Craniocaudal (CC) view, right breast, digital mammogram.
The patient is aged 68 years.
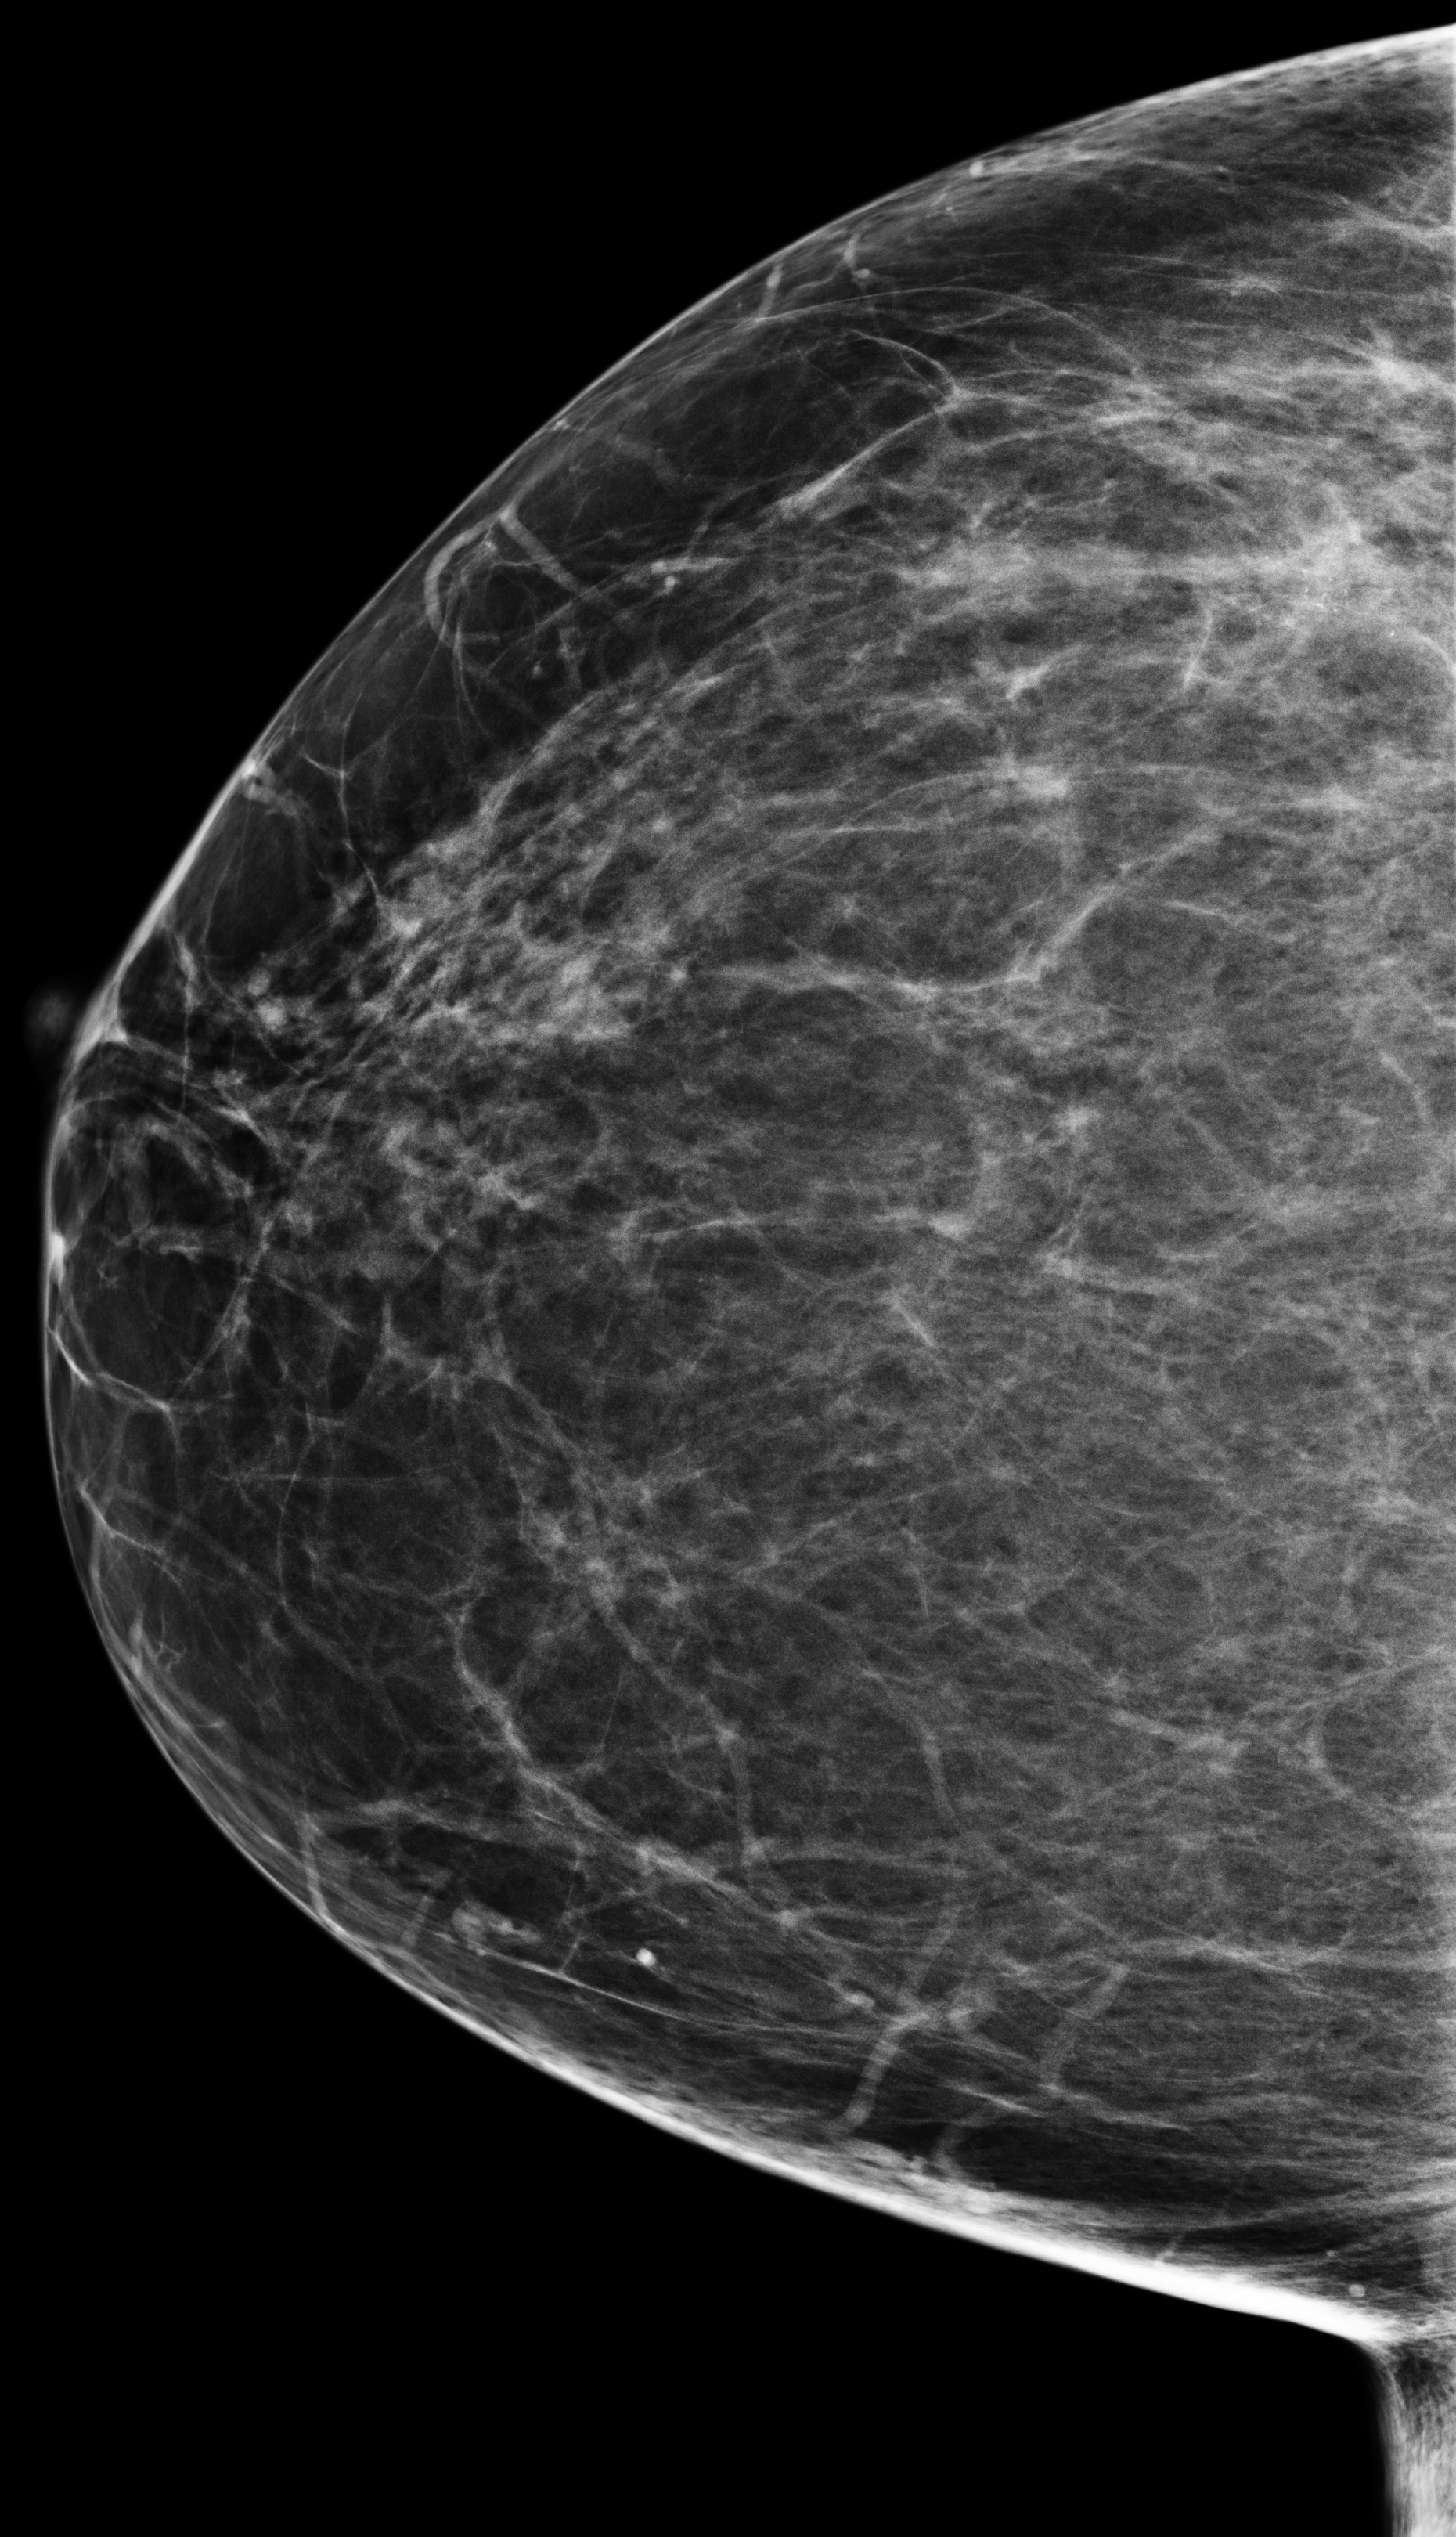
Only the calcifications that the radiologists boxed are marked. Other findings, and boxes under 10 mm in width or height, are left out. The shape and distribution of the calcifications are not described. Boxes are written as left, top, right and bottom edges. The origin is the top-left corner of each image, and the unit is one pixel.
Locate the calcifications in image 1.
The radiologists marked calcifications in image 1: {"left": 1202, "top": 511, "right": 1443, "bottom": 684}.
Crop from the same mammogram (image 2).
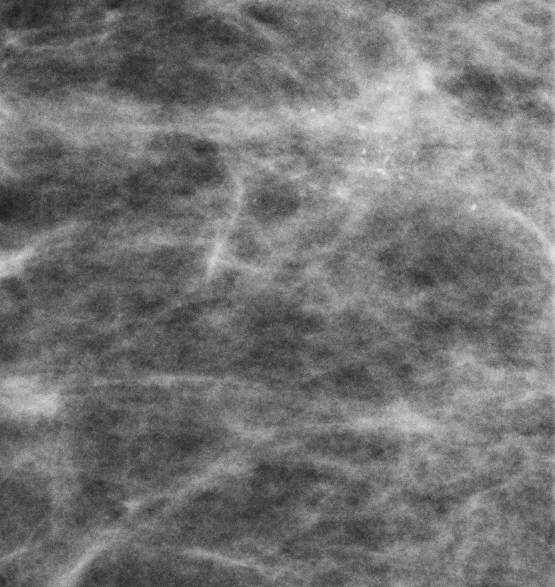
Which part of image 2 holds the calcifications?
The marked calcifications lie within {"left": 230, "top": 51, "right": 538, "bottom": 272} in image 2.